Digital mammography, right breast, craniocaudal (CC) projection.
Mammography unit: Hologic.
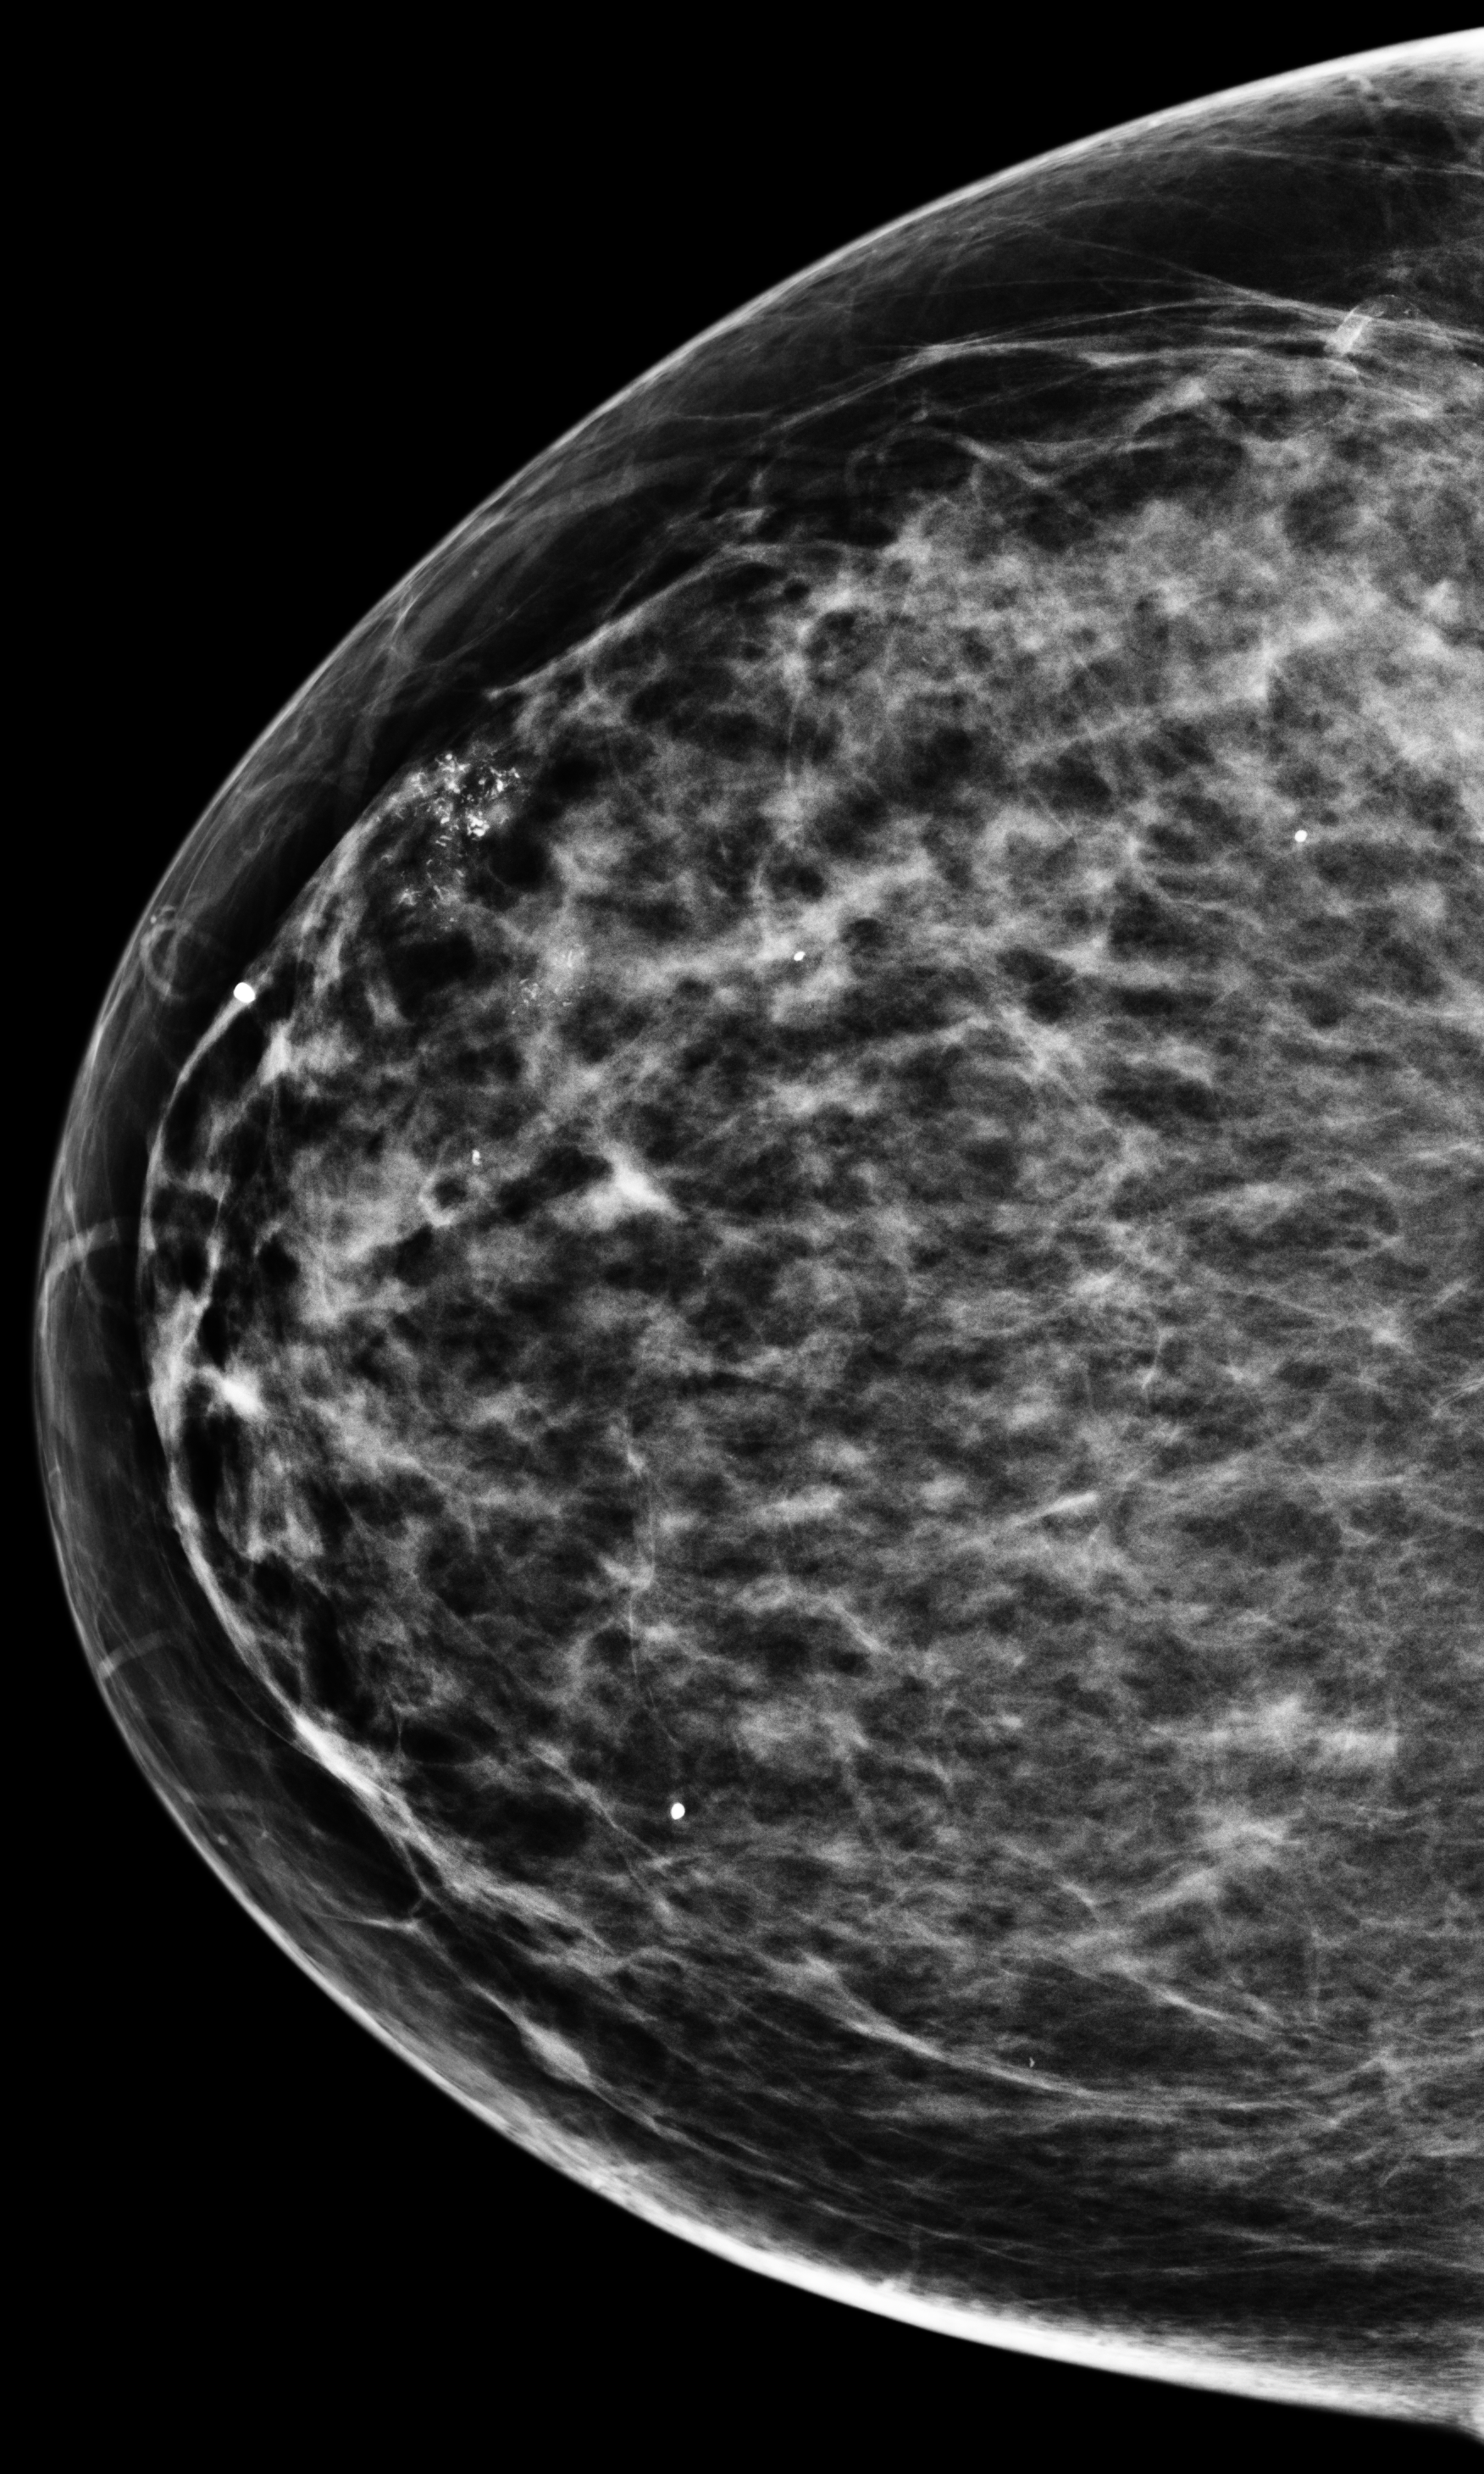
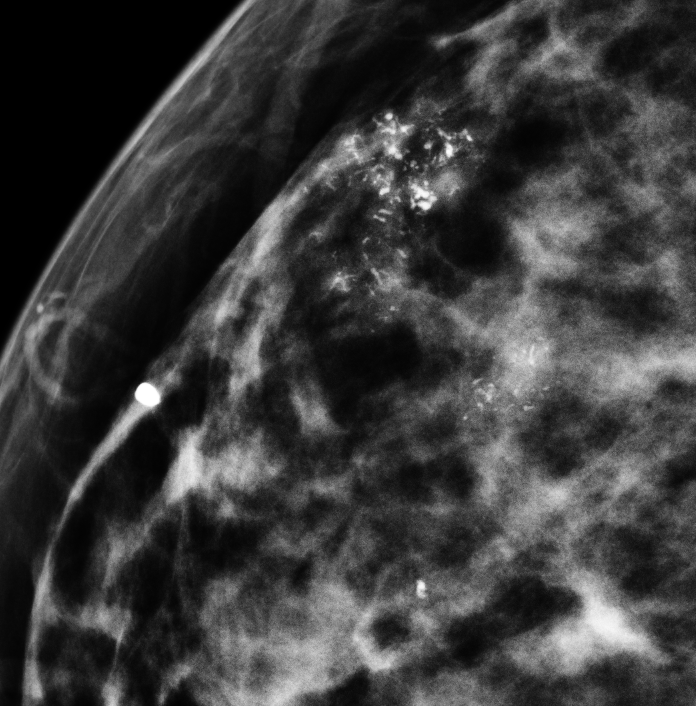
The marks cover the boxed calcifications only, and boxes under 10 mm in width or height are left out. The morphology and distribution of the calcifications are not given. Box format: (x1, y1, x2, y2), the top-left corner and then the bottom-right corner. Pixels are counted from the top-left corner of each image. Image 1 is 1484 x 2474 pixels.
The radiologists marked calcifications in image 1: (351, 745, 551, 912) and (513, 936, 649, 1070).
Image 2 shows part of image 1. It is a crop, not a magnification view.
In image 2, two boxes mark calcifications, at (273, 102, 509, 300) and (465, 328, 625, 486).